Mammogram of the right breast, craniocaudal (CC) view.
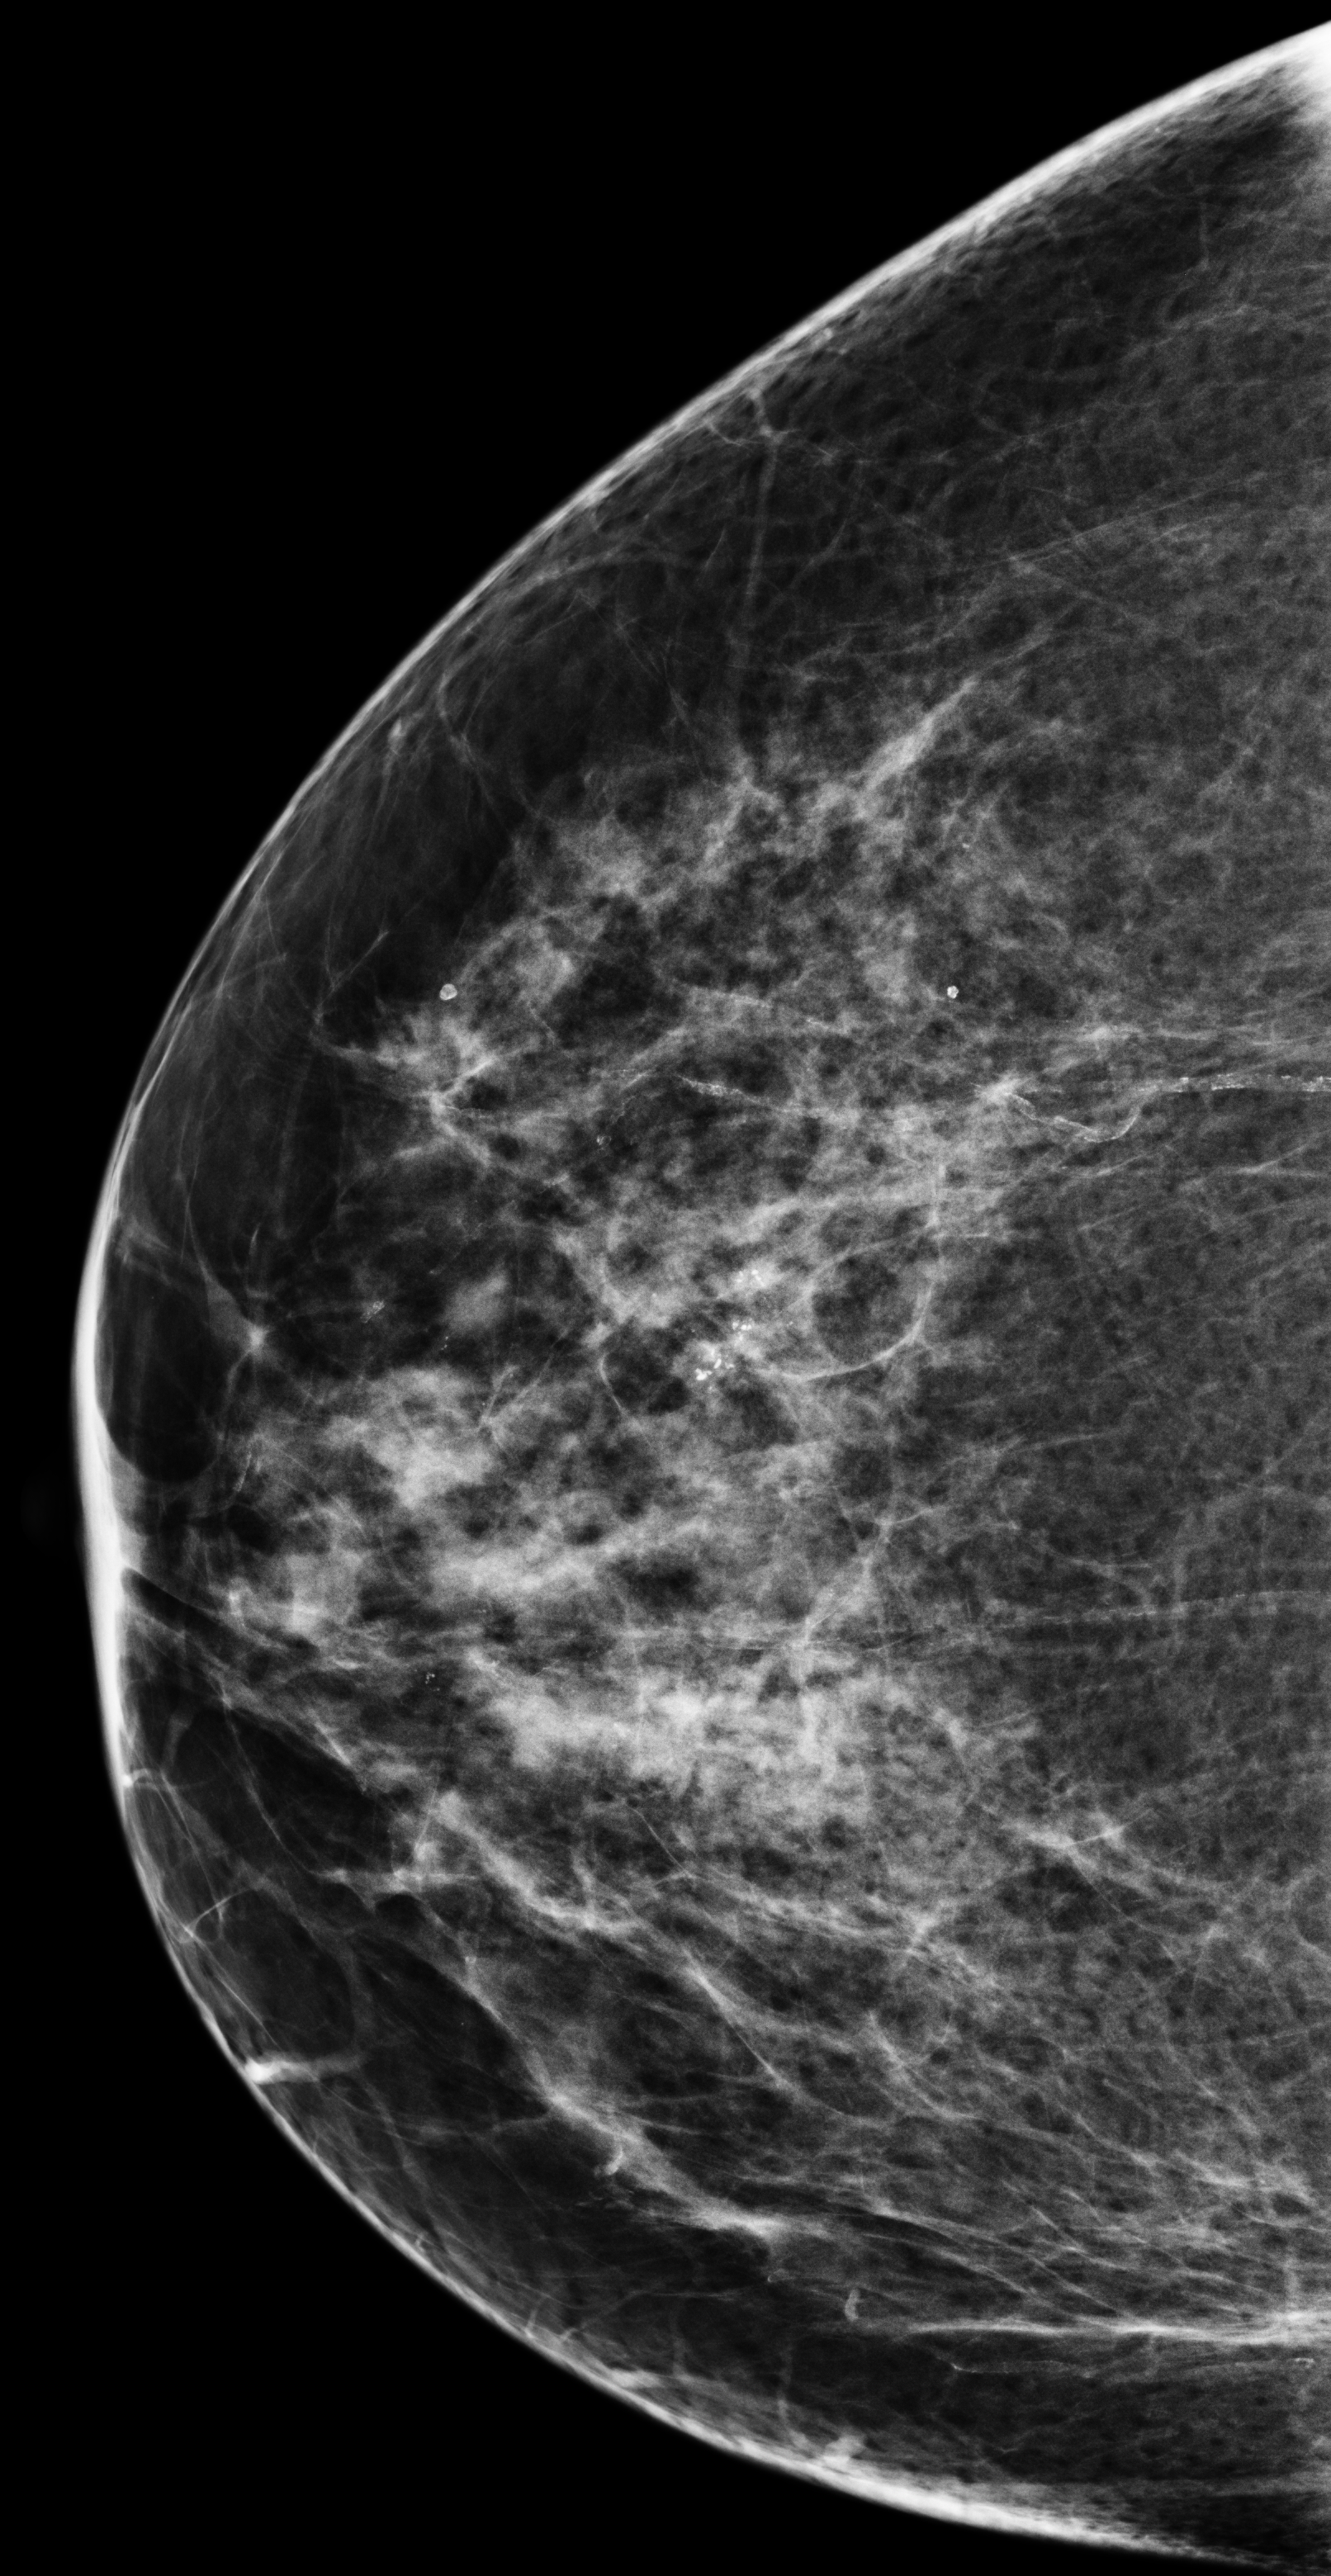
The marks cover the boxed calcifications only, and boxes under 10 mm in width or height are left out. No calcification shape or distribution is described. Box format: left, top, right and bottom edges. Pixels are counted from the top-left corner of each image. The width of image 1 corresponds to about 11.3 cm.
{"image": 1, "finding": "calcifications", "boxes": [{"left": 609, "top": 1206, "right": 822, "bottom": 1413}], "box_sizes": ["18 x 18 mm"]}
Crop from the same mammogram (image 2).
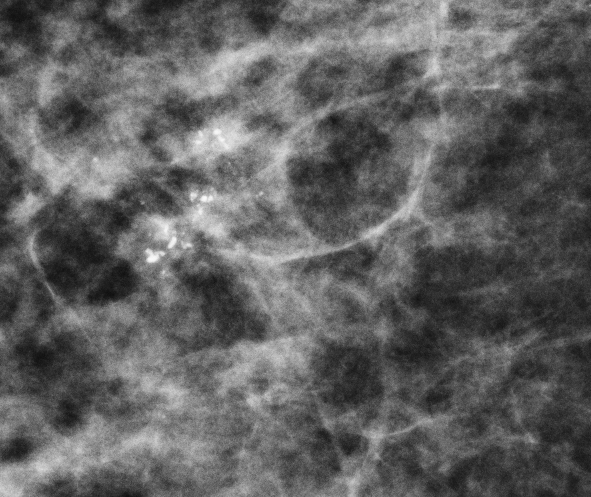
{"image": 2, "finding": "calcifications", "boxes": [{"left": 40, "top": 52, "right": 299, "bottom": 302}]}